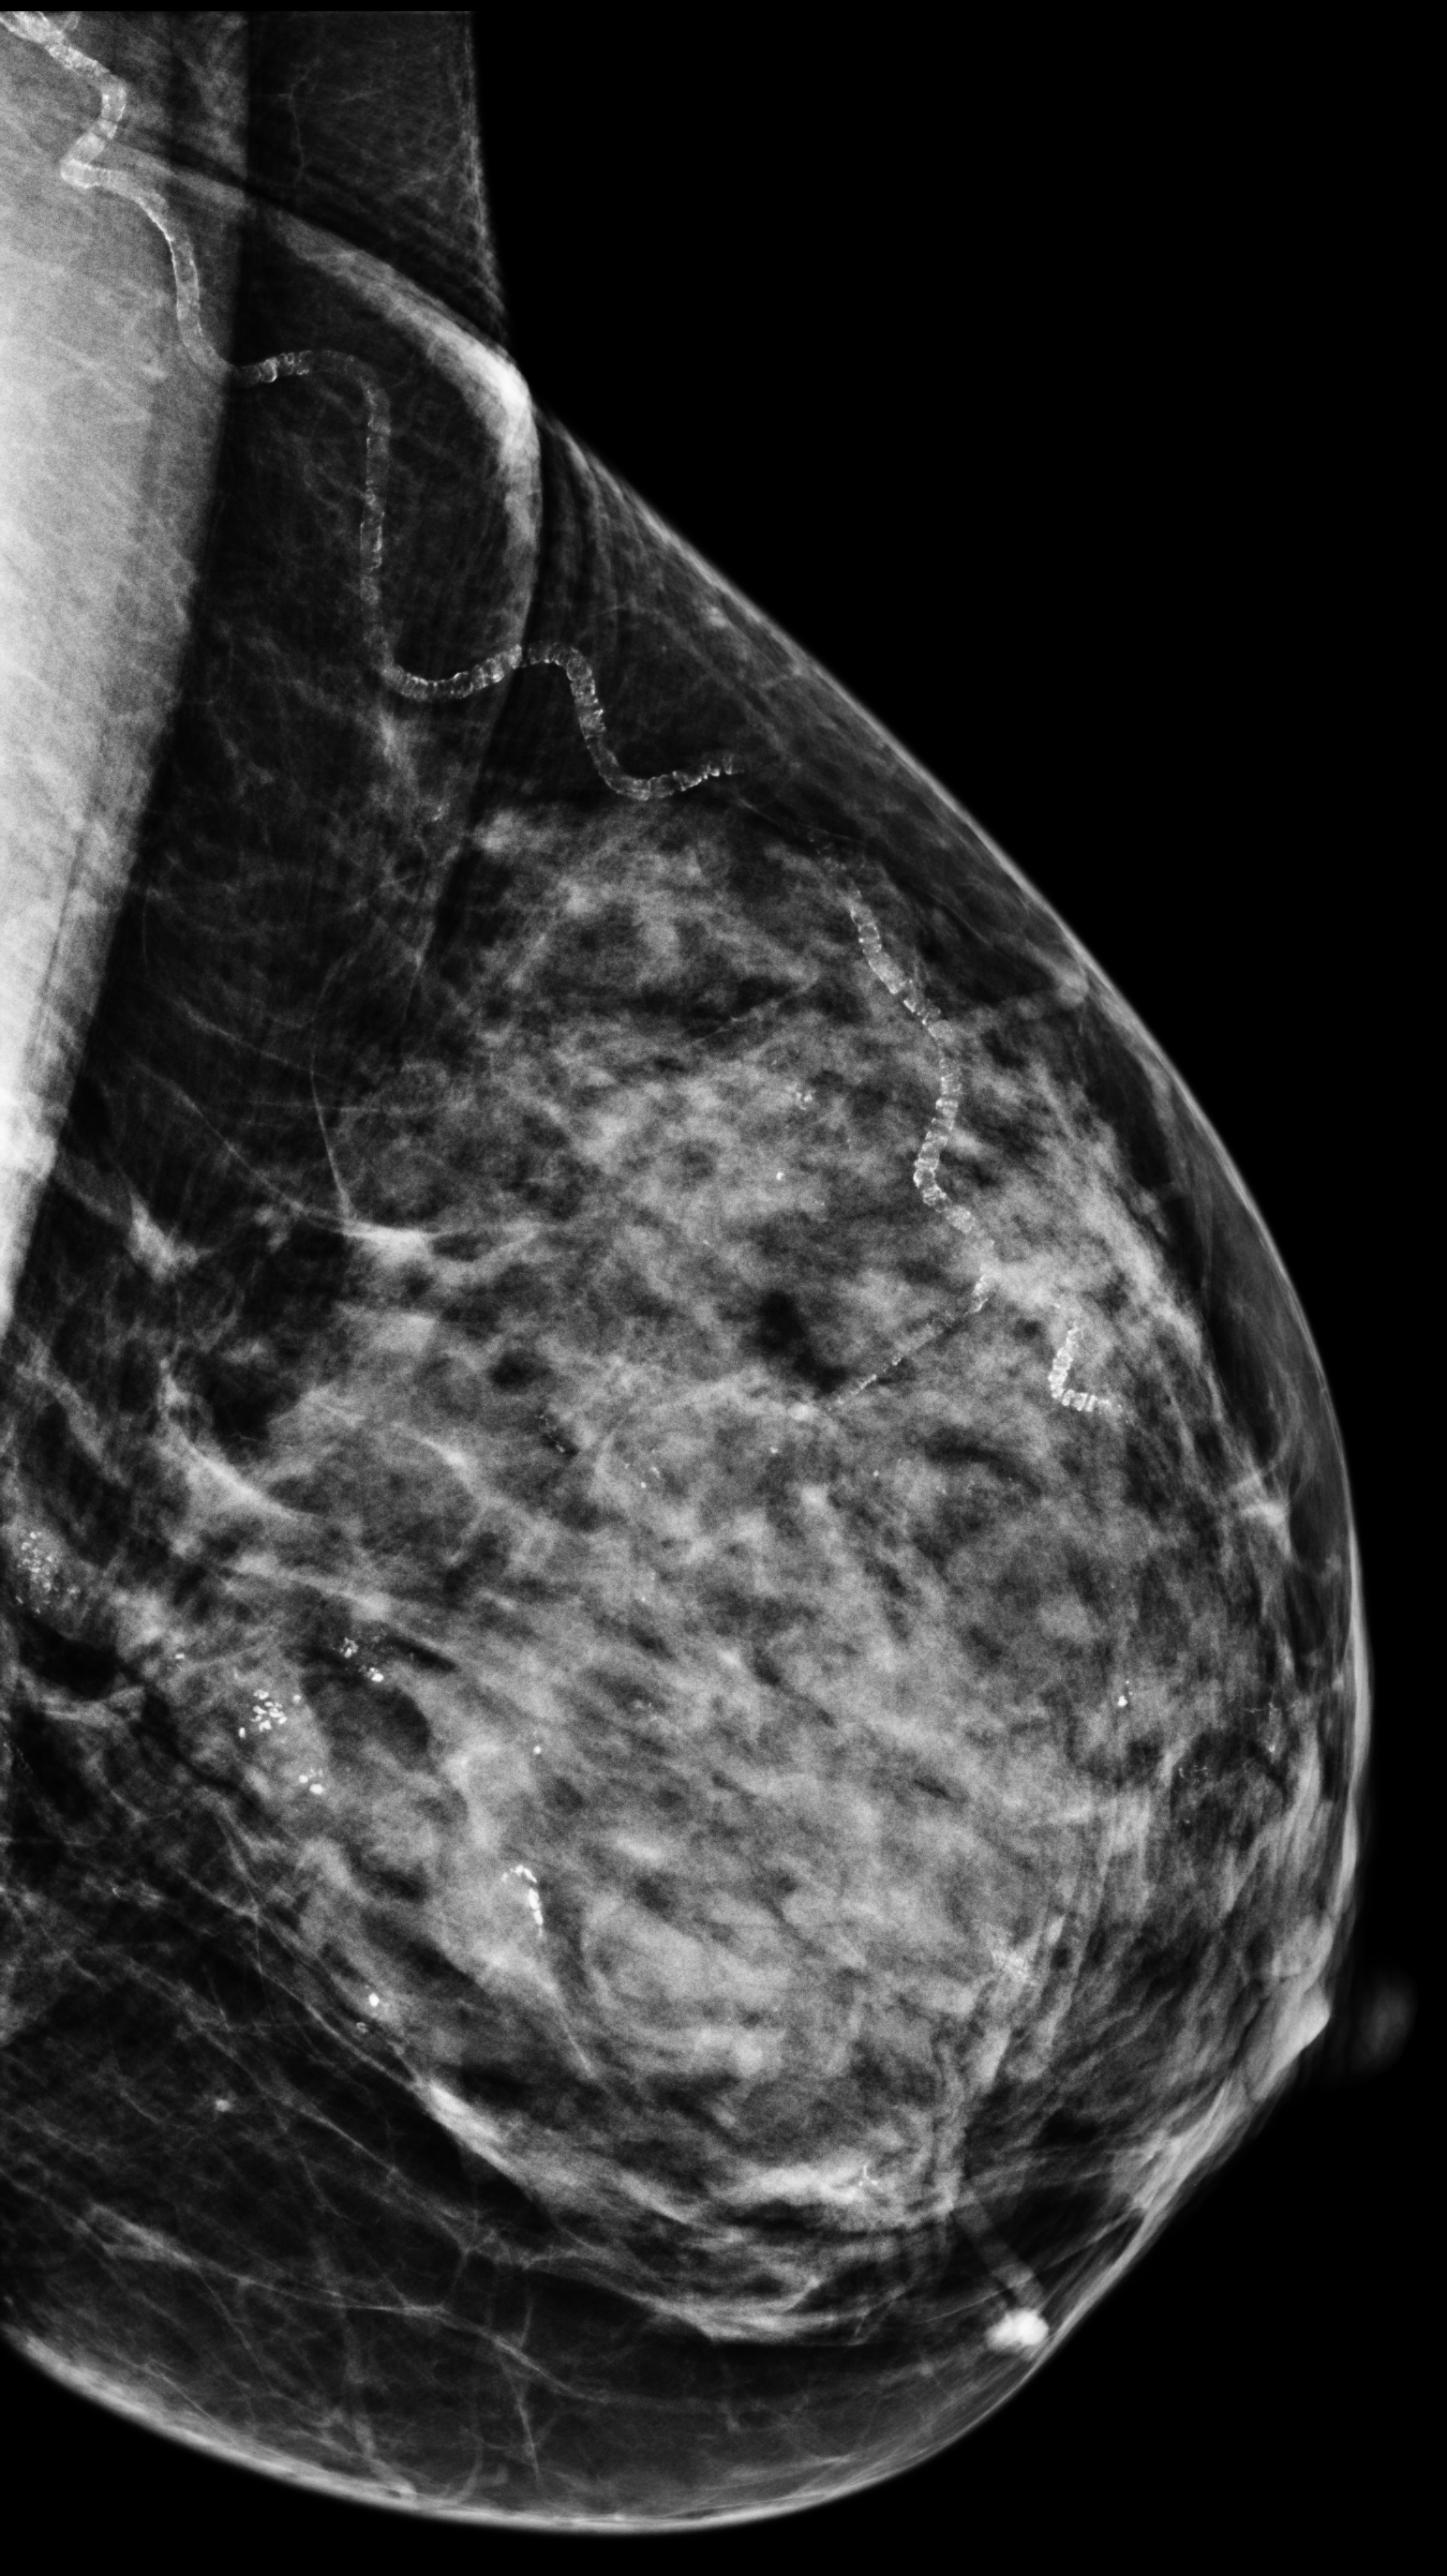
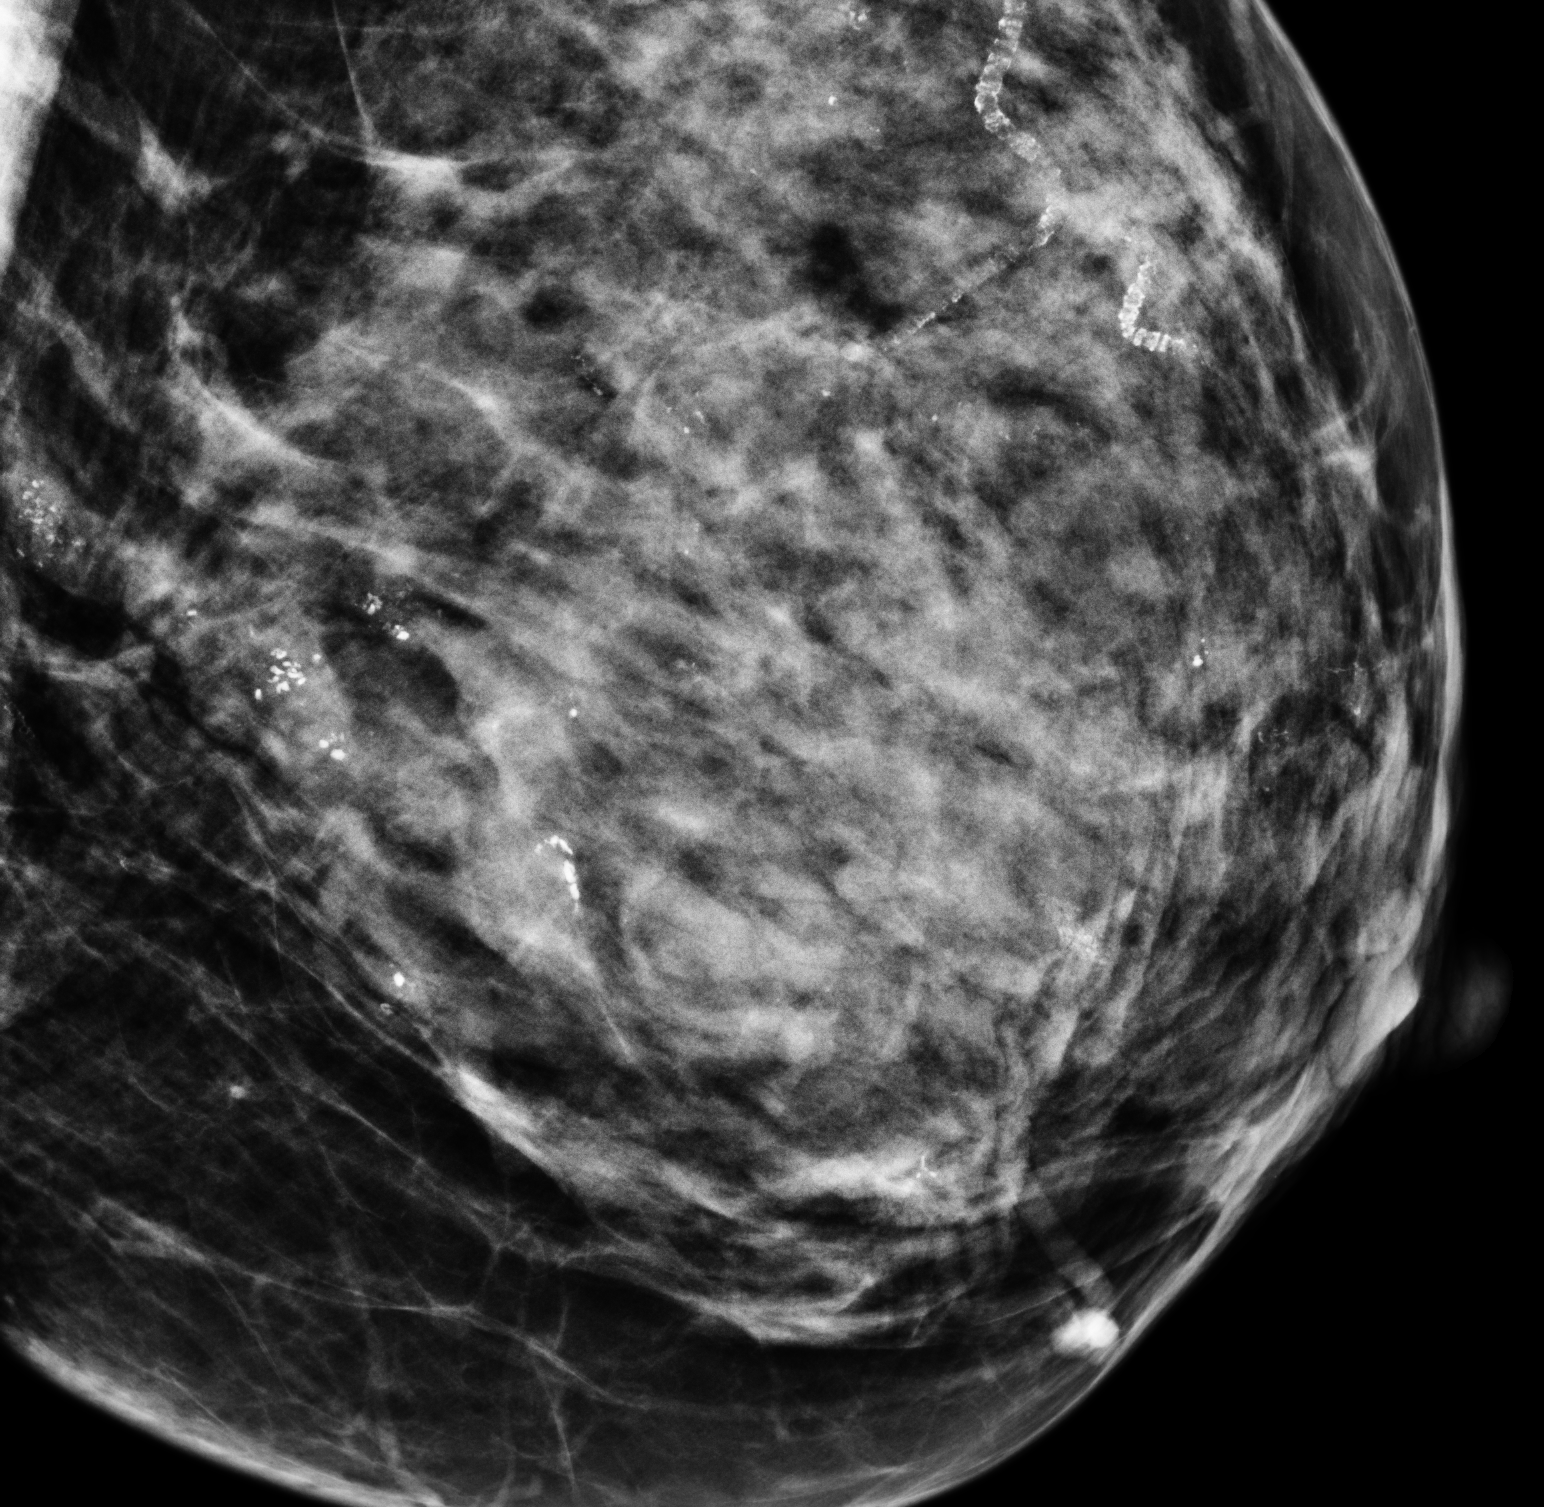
Left mediolateral oblique (MLO) mammogram.
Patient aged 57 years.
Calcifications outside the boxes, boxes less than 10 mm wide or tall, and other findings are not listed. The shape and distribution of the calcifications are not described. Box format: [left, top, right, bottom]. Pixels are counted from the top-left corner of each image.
The radiologists marked calcifications in image 1: [0, 1401, 598, 2007] and [1095, 1634, 1339, 1880].
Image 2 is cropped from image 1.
In image 2, the boxes around the marked calcifications lie at [0, 341, 638, 987] and [1168, 589, 1429, 851].